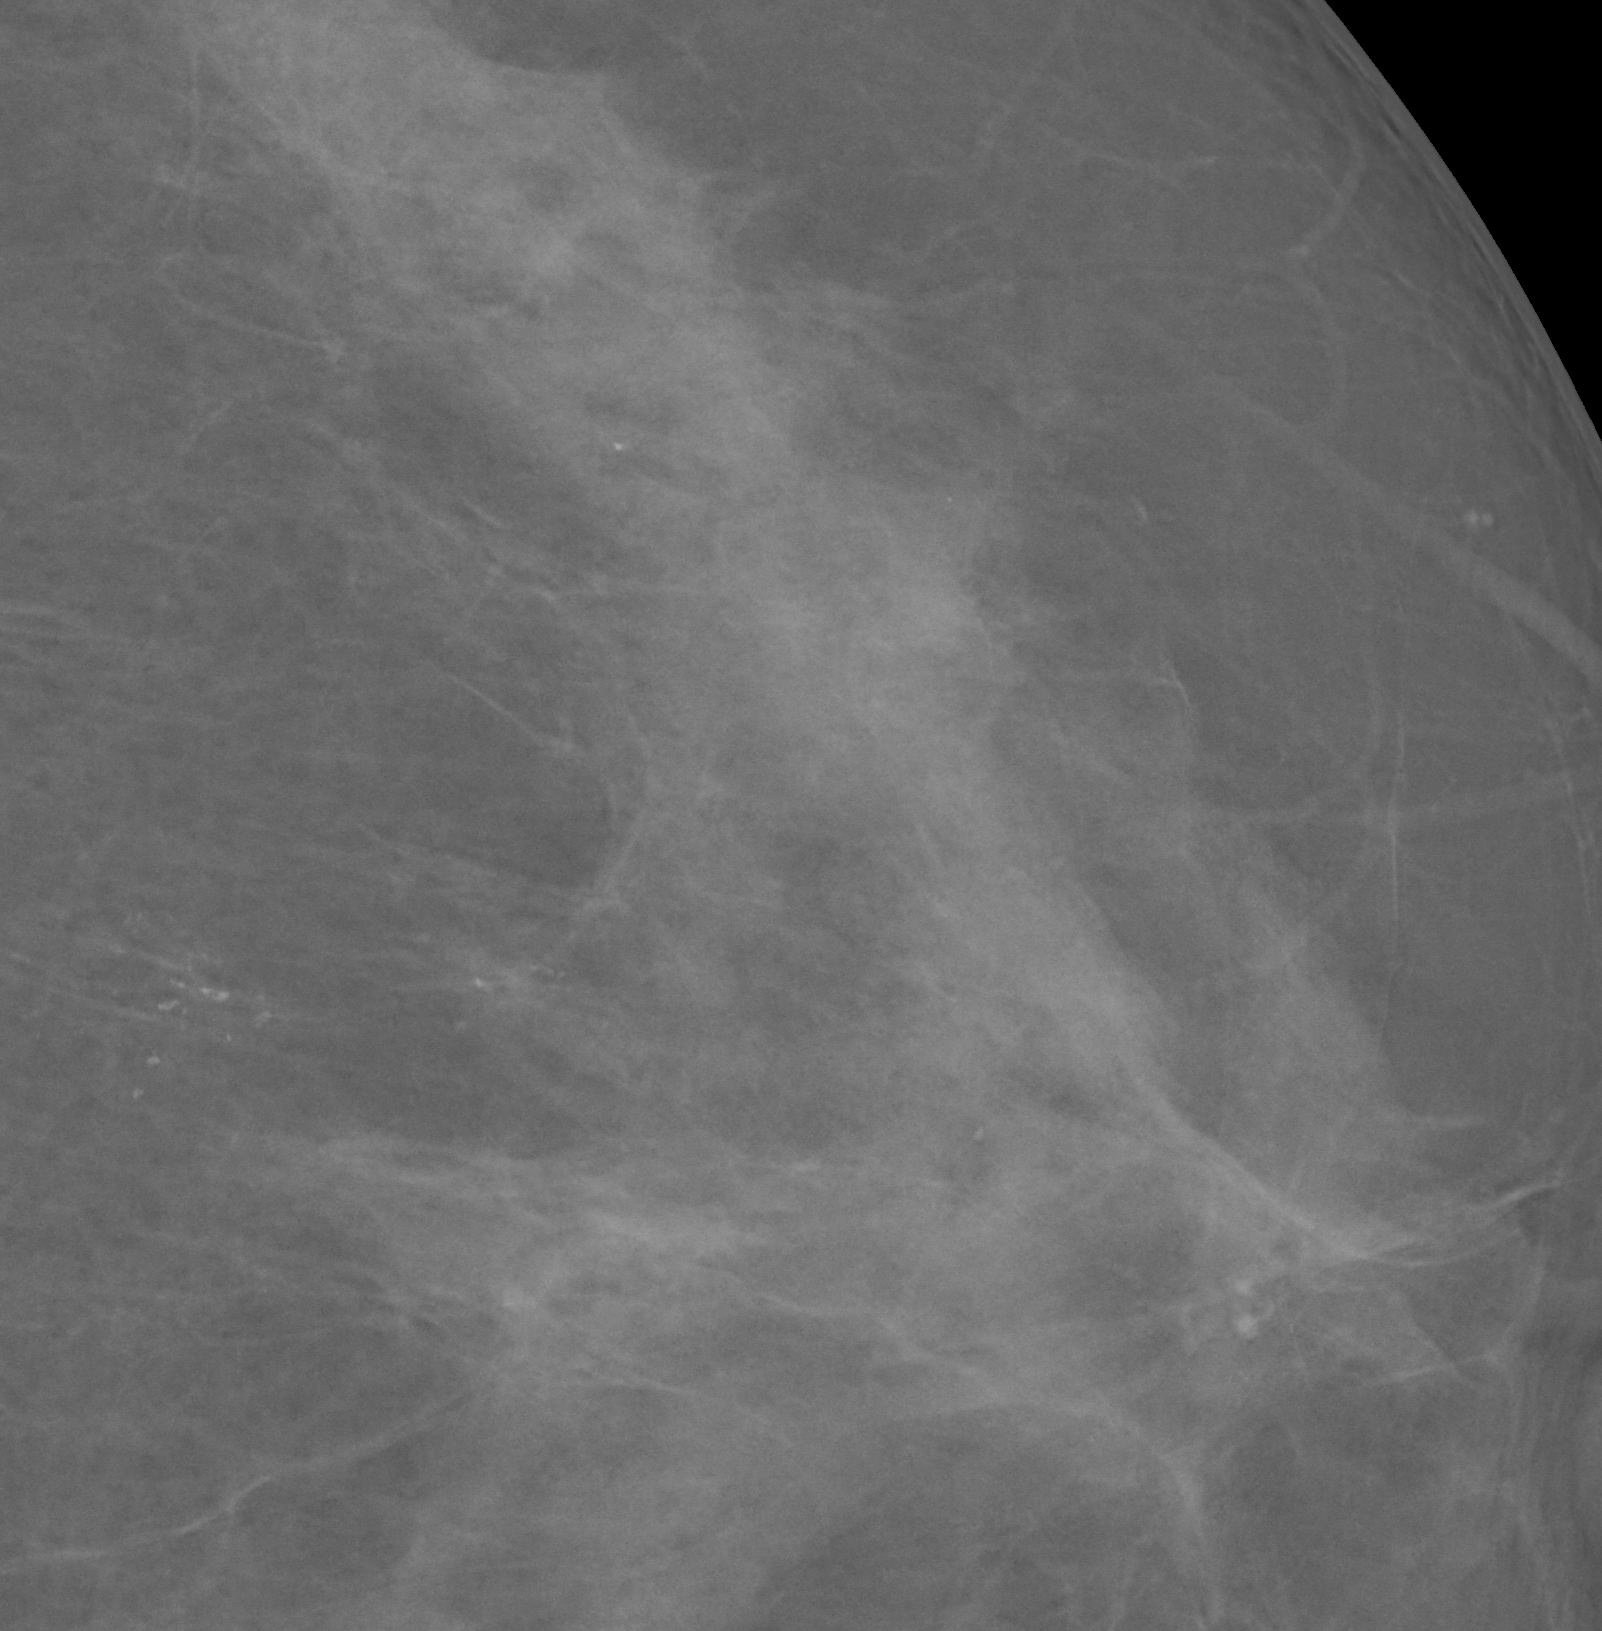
Close-up crop from a mammogram.
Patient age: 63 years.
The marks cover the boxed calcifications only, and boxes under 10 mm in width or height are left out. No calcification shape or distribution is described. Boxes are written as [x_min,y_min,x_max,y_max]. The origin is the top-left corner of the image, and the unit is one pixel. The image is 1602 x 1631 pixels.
In the image, one box marks calcifications, at [17,859,624,1107].